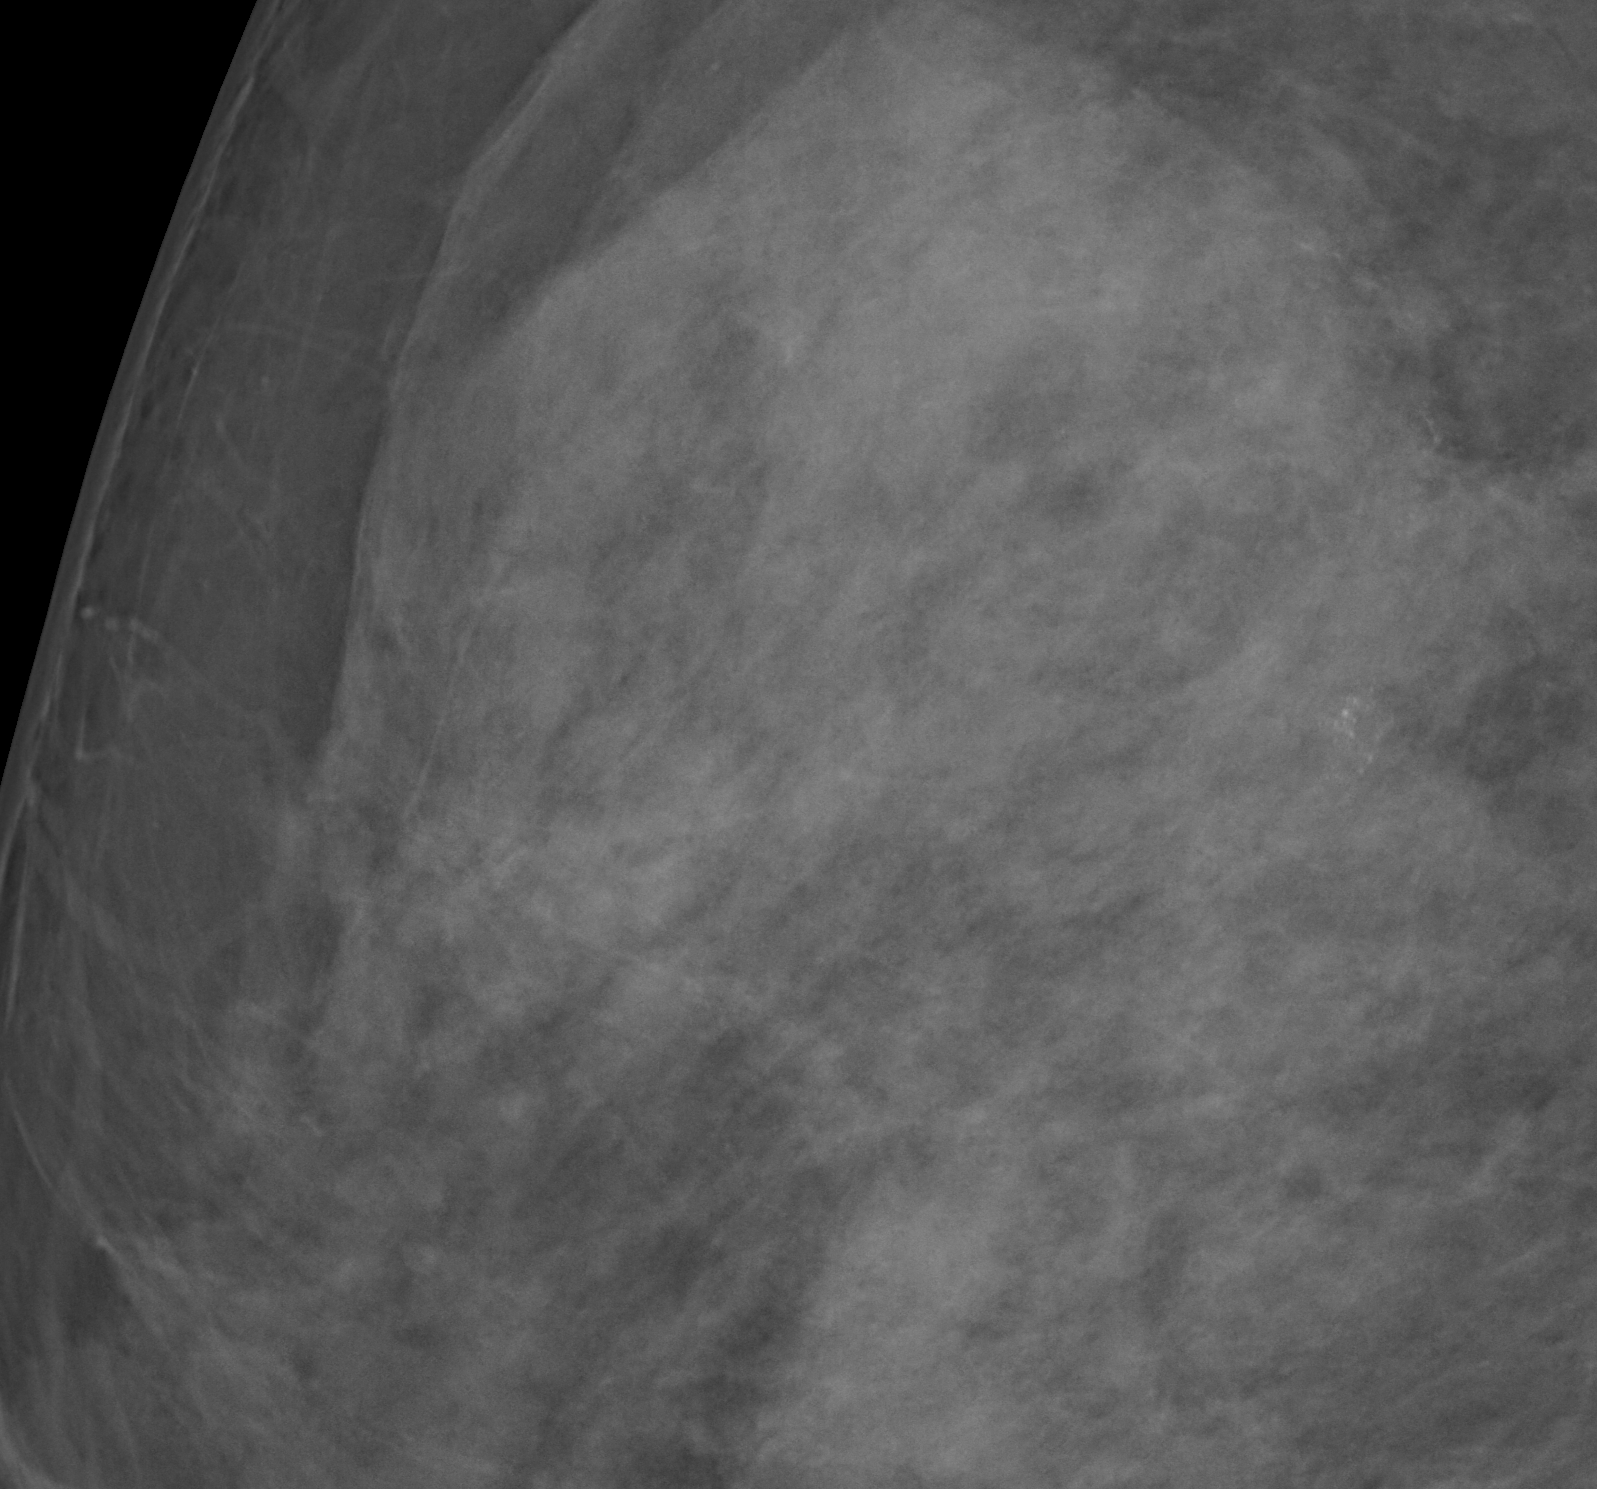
Cropped detail of a digital mammogram.
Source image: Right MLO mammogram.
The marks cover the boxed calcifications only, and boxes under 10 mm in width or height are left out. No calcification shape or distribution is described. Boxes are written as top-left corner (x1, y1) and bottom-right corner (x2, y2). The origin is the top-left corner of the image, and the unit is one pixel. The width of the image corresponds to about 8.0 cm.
In the image, one box marks calcifications, at {"x1": 1247, "y1": 218, "x2": 1520, "y2": 791}.
Size of the box: about 14 x 29 mm (width x height).